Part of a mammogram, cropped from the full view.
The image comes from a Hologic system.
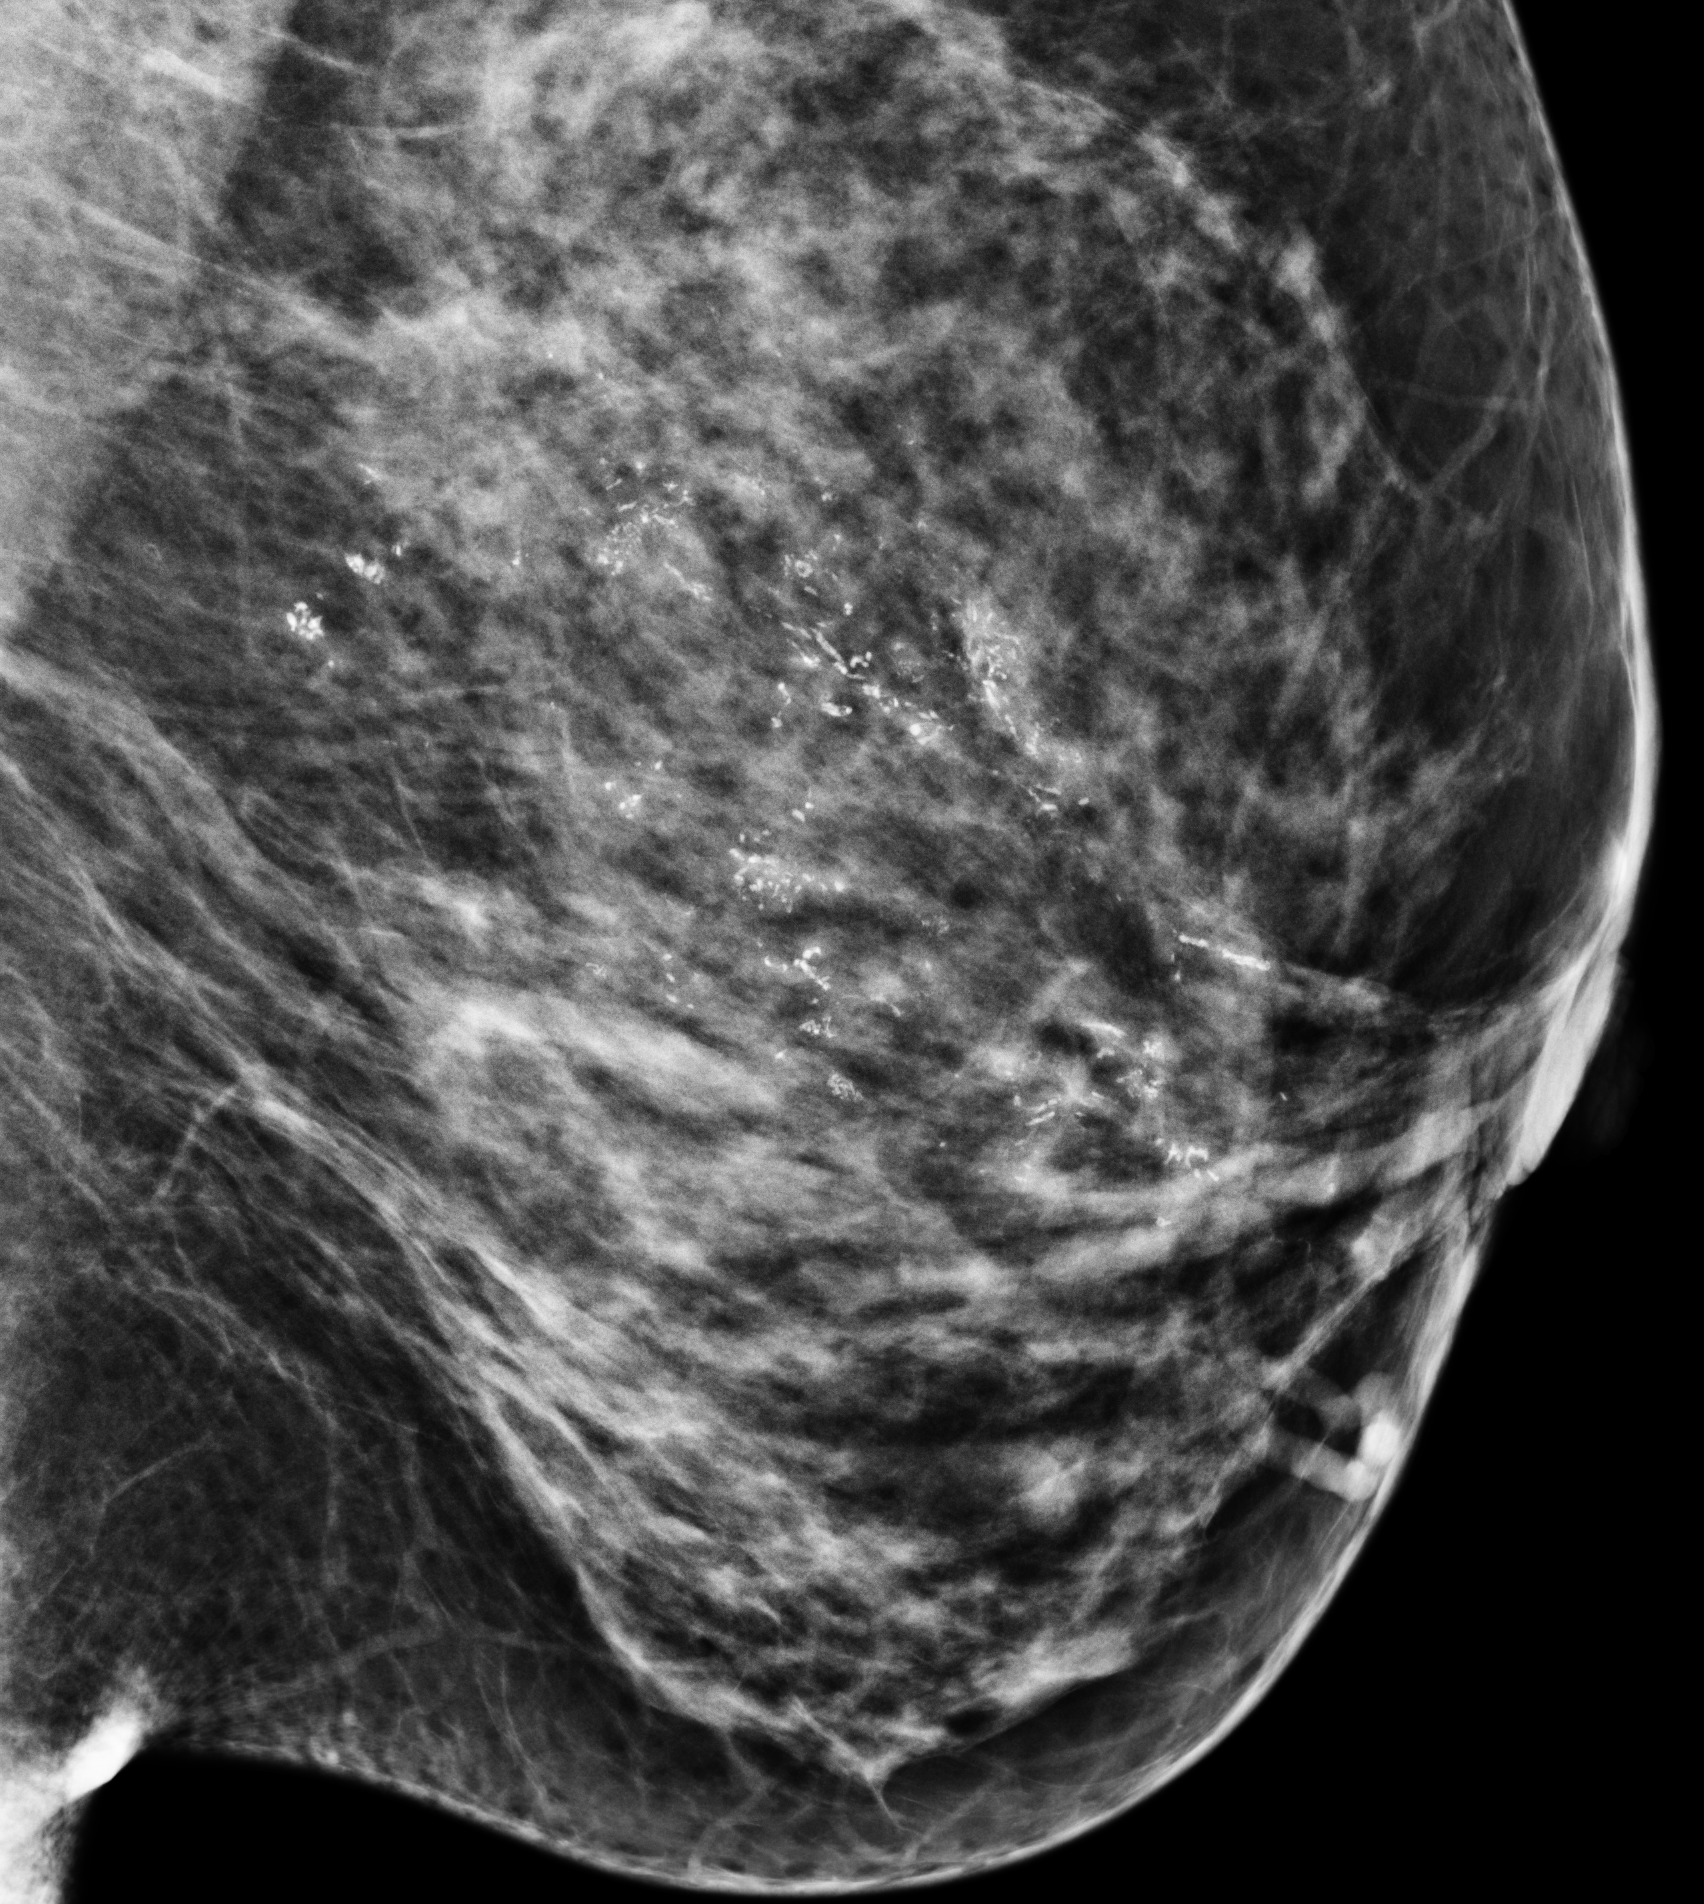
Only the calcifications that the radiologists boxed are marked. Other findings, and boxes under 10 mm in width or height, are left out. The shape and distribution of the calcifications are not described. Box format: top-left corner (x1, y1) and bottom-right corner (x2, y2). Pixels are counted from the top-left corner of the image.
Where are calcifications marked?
The radiologists marked microcalcifications: {"x1": 268, "y1": 349, "x2": 1411, "y2": 1237}.